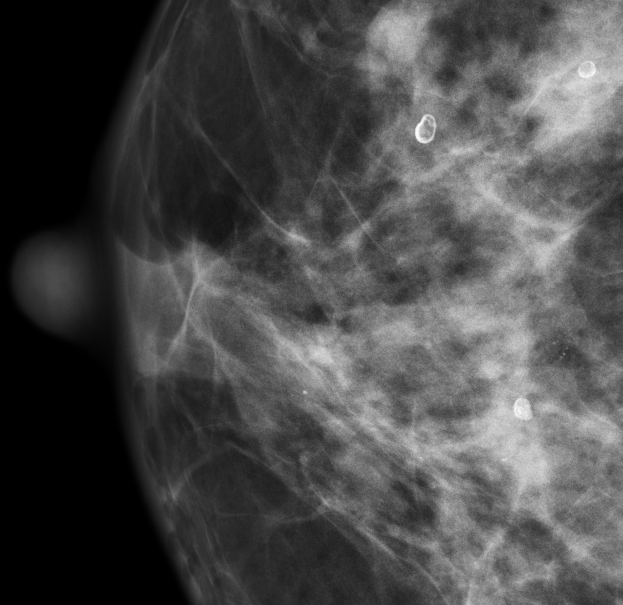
This image is cropped from a mammogram.
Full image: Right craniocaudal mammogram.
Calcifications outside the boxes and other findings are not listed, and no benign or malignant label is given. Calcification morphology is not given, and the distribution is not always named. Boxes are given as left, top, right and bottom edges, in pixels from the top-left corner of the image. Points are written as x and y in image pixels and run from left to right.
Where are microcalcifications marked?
Microcalcifications are marked (one box): {"left": 524, "top": 320, "right": 597, "bottom": 377}.
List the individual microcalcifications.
The radiologists marked 4 calcifications individually, at {"x": 554, "y": 343}, {"x": 561, "y": 357}, {"x": 564, "y": 354}, {"x": 566, "y": 347}.